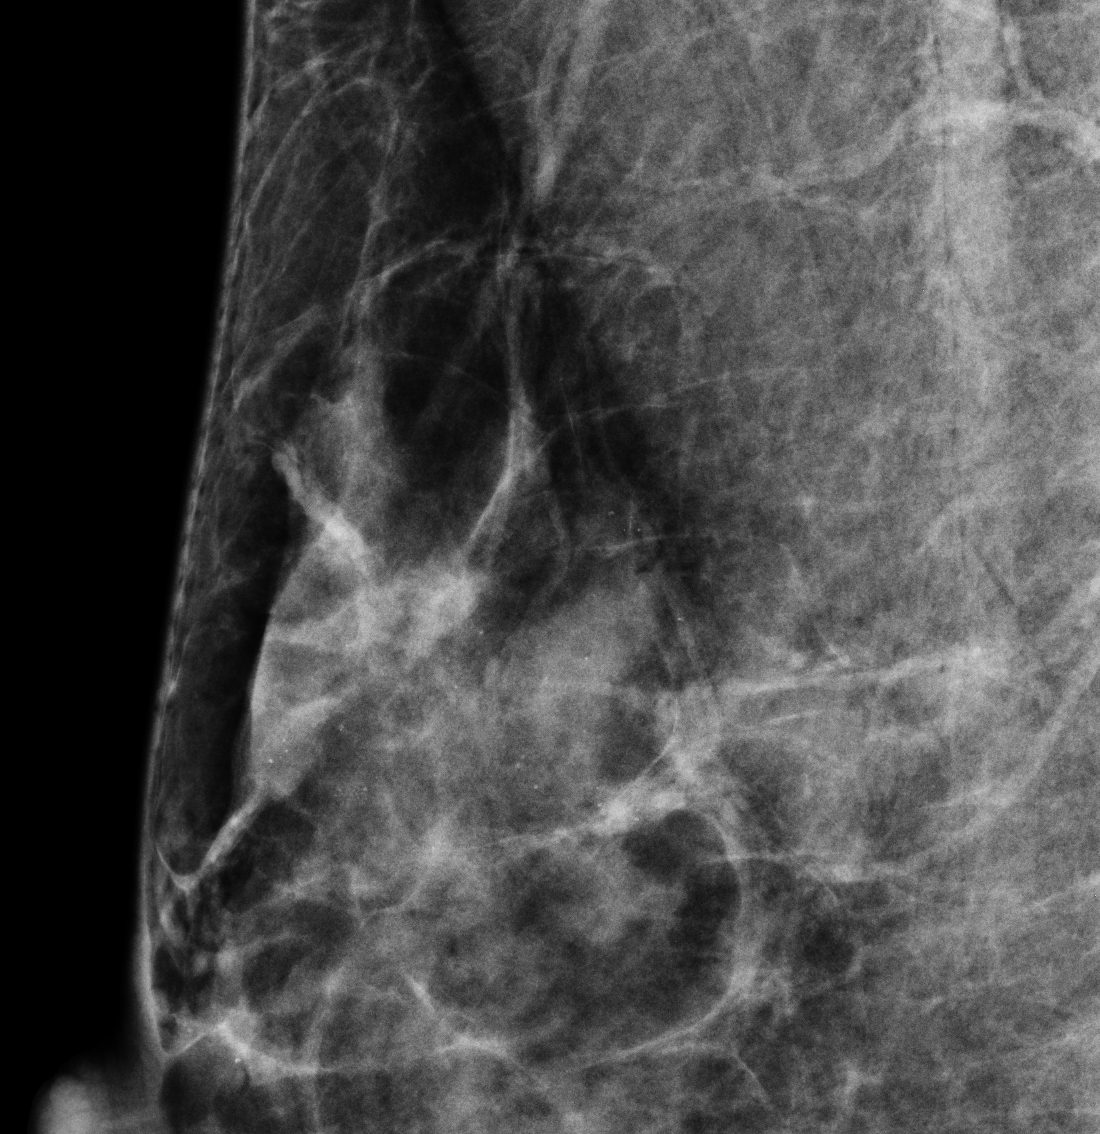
Cropped detail of a digital mammogram.
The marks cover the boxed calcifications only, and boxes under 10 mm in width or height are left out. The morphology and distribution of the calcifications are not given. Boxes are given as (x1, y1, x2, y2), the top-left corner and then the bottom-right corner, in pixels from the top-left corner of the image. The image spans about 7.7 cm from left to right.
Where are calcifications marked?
The radiologists marked calcifications: (270, 576, 640, 855).
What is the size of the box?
Size of the box: about 26 x 20 mm (width x height).